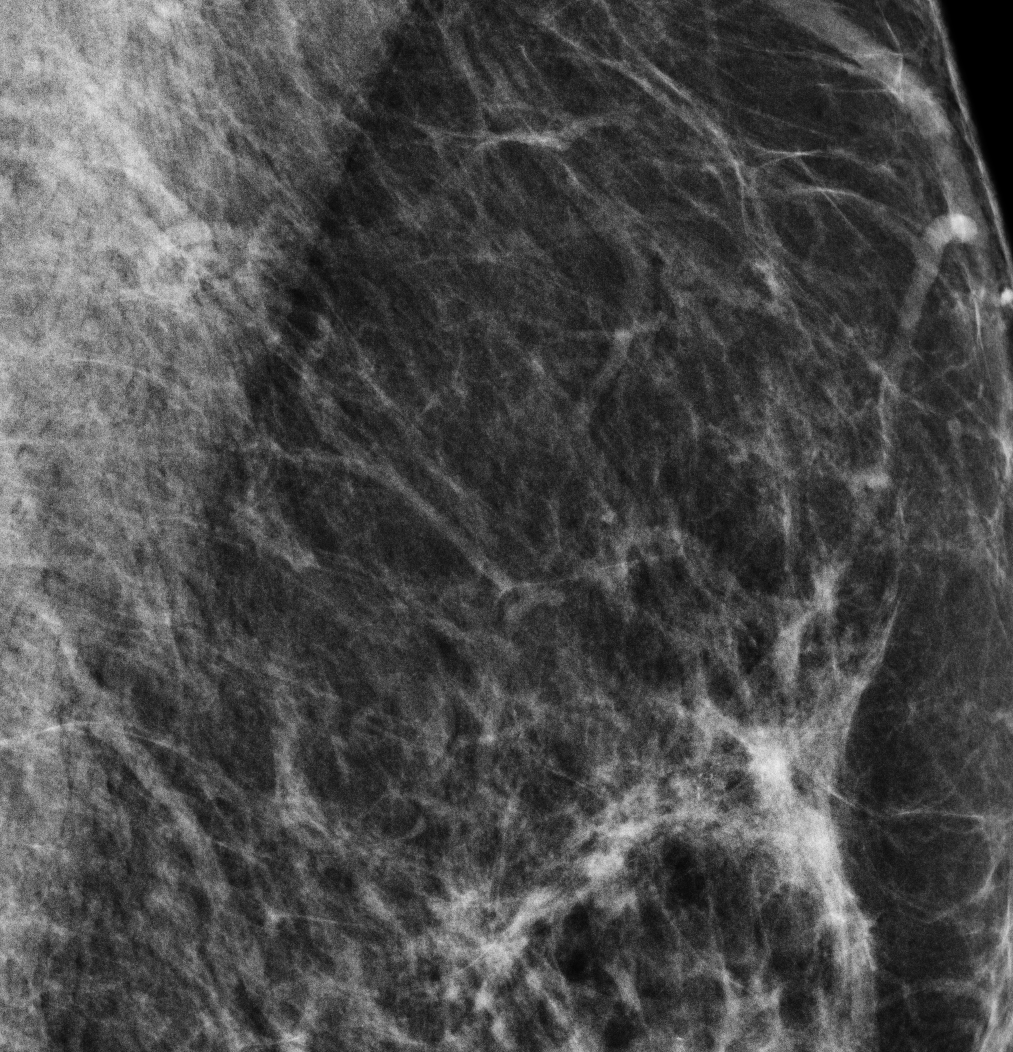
Cropped detail of a digital mammogram.
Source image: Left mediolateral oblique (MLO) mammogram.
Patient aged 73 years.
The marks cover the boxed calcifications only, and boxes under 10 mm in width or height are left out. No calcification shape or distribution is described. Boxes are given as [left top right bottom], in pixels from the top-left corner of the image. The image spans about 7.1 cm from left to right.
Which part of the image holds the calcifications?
In the image, one box marks microcalcifications, at [573 662 864 892].
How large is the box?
Size of the box: about 20 x 16 mm (width x height).